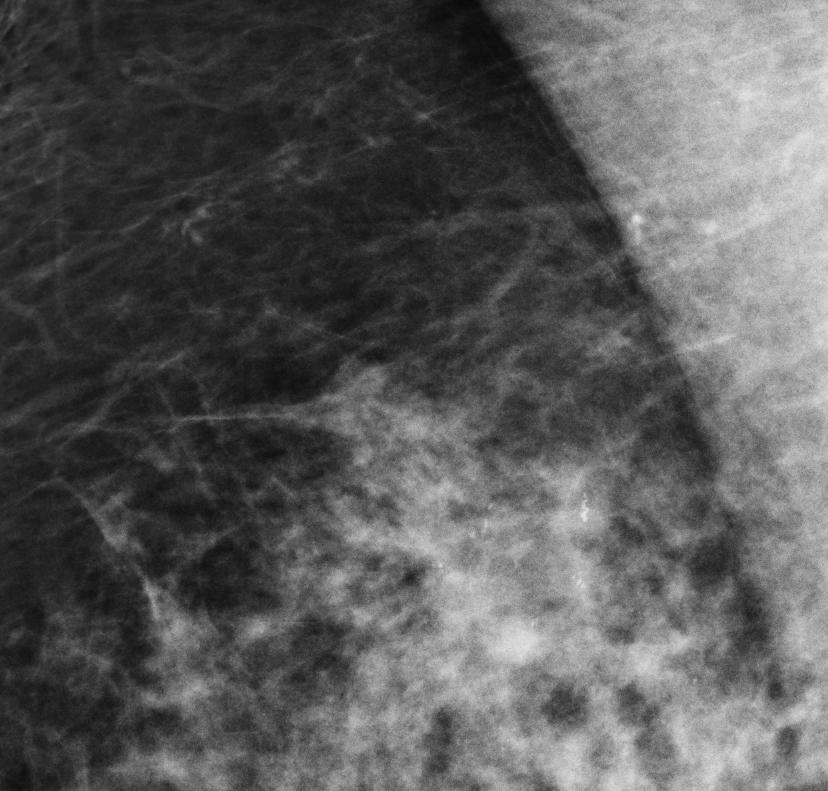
This image is cropped from a mammogram.
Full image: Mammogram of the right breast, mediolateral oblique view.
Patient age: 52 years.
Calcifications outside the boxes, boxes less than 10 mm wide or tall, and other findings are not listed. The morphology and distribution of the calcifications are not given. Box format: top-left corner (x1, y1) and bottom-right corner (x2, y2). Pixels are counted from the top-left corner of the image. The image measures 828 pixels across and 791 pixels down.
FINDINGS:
Marked: microcalcifications, at (x1=425, y1=399, x2=663, y2=637).